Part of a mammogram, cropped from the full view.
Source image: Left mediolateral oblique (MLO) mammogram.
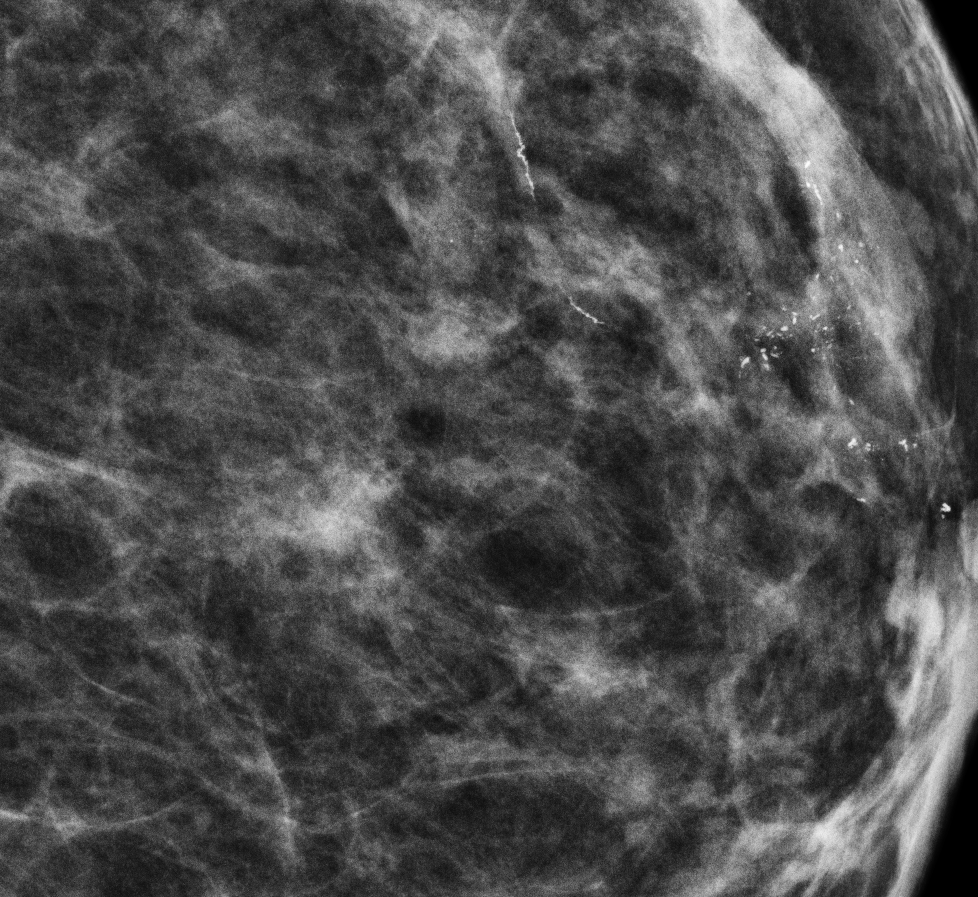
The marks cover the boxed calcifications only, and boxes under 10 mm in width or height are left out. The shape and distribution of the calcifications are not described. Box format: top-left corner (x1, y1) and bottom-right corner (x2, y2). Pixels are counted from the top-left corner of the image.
The radiologists marked calcifications: (x1=749, y1=182, x2=942, y2=494).